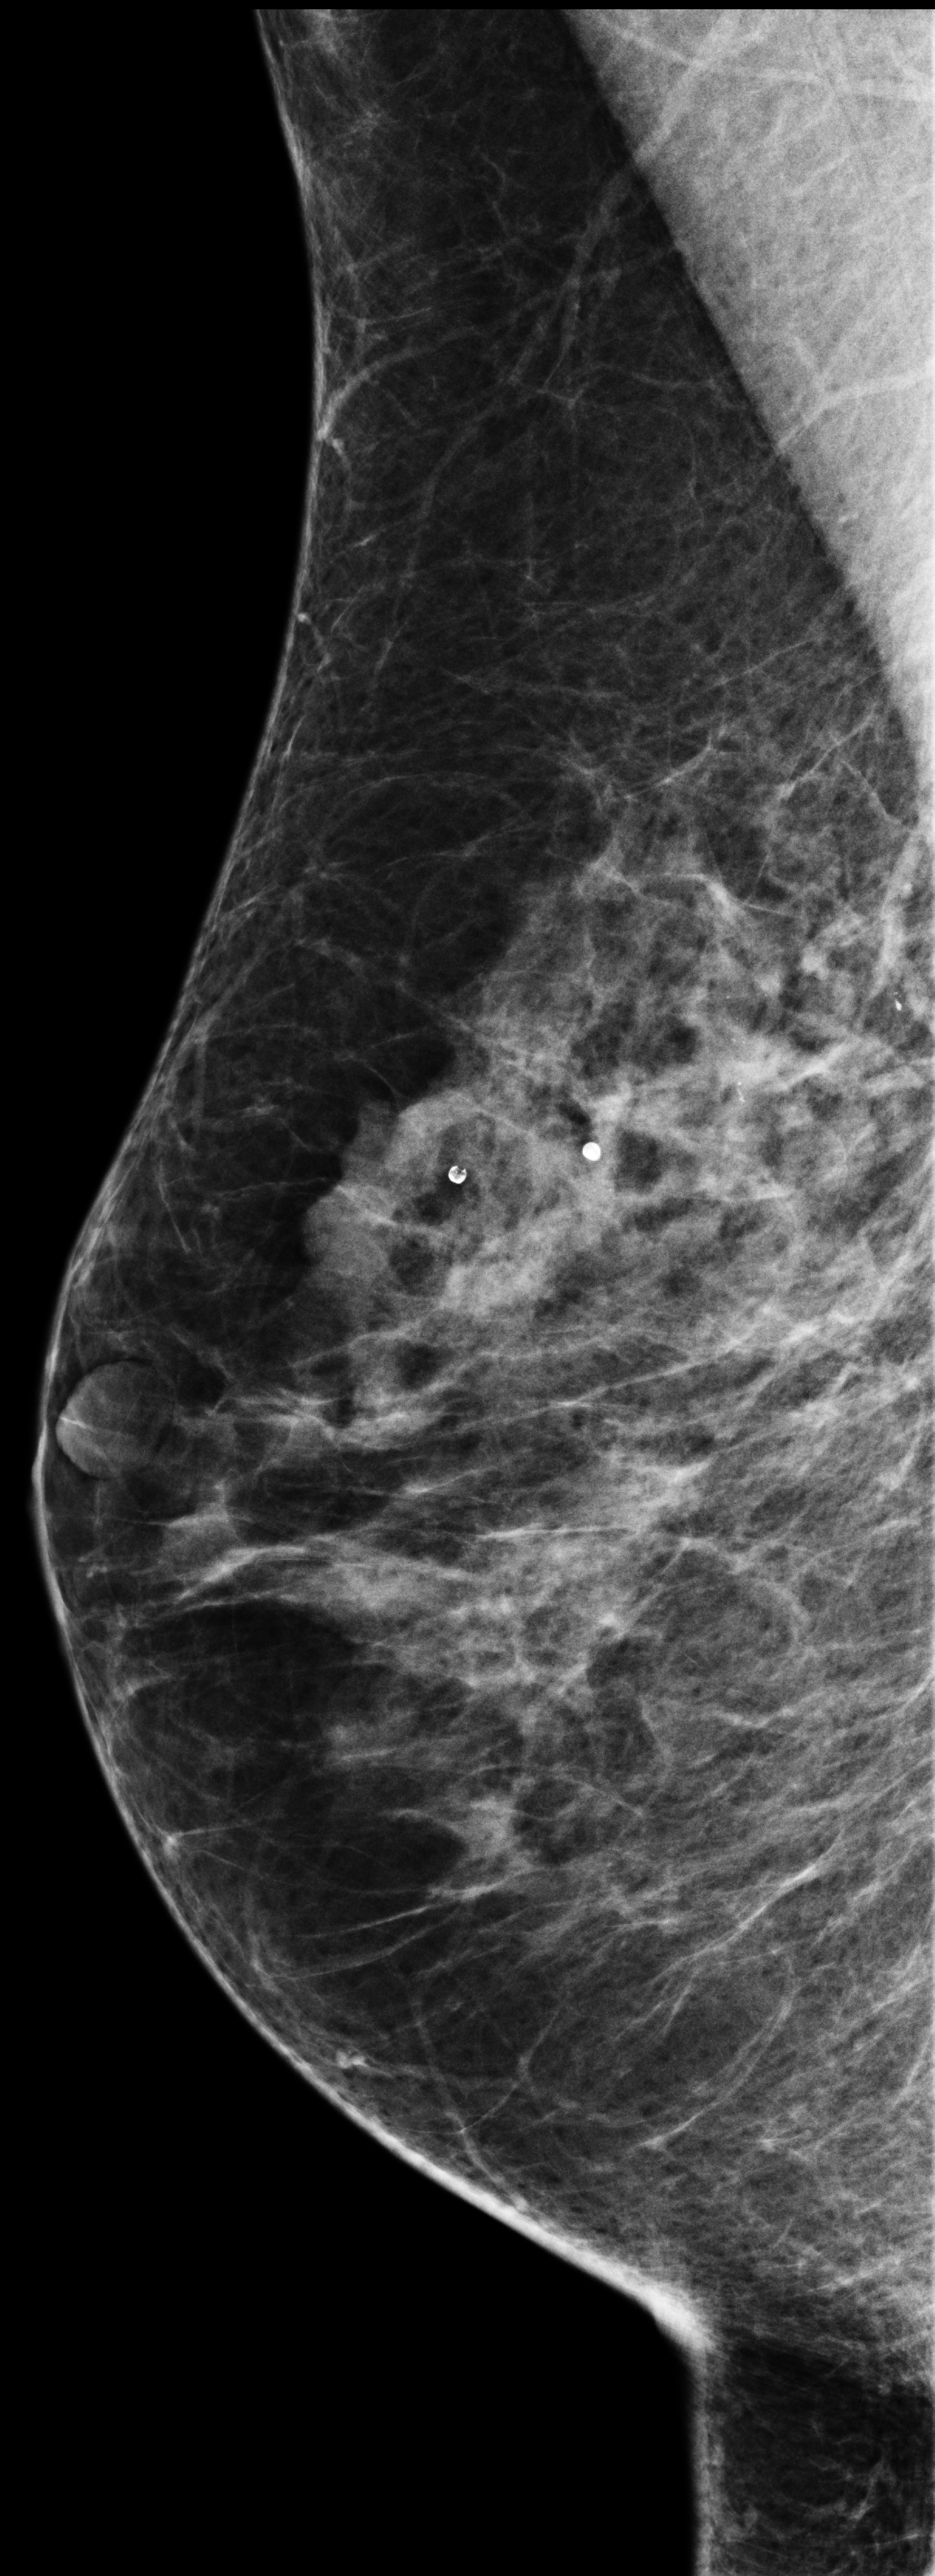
Examination: mammography. Right breast, mediolateral oblique view.
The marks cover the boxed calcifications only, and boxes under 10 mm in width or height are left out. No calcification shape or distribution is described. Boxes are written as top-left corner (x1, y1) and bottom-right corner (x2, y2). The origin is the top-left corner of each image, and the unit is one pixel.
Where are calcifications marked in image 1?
Marked in image 1: microcalcifications, at (x1=700, y1=989, x2=916, y2=1112).
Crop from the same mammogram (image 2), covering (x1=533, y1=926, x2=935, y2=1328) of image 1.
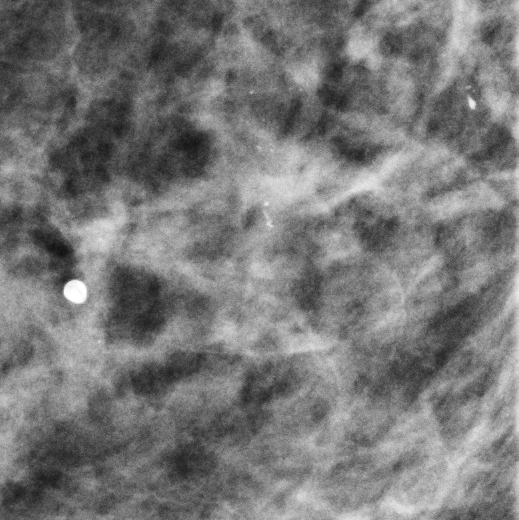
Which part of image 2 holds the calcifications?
Marked in image 2: microcalcifications, at (x1=215, y1=82, x2=495, y2=240).